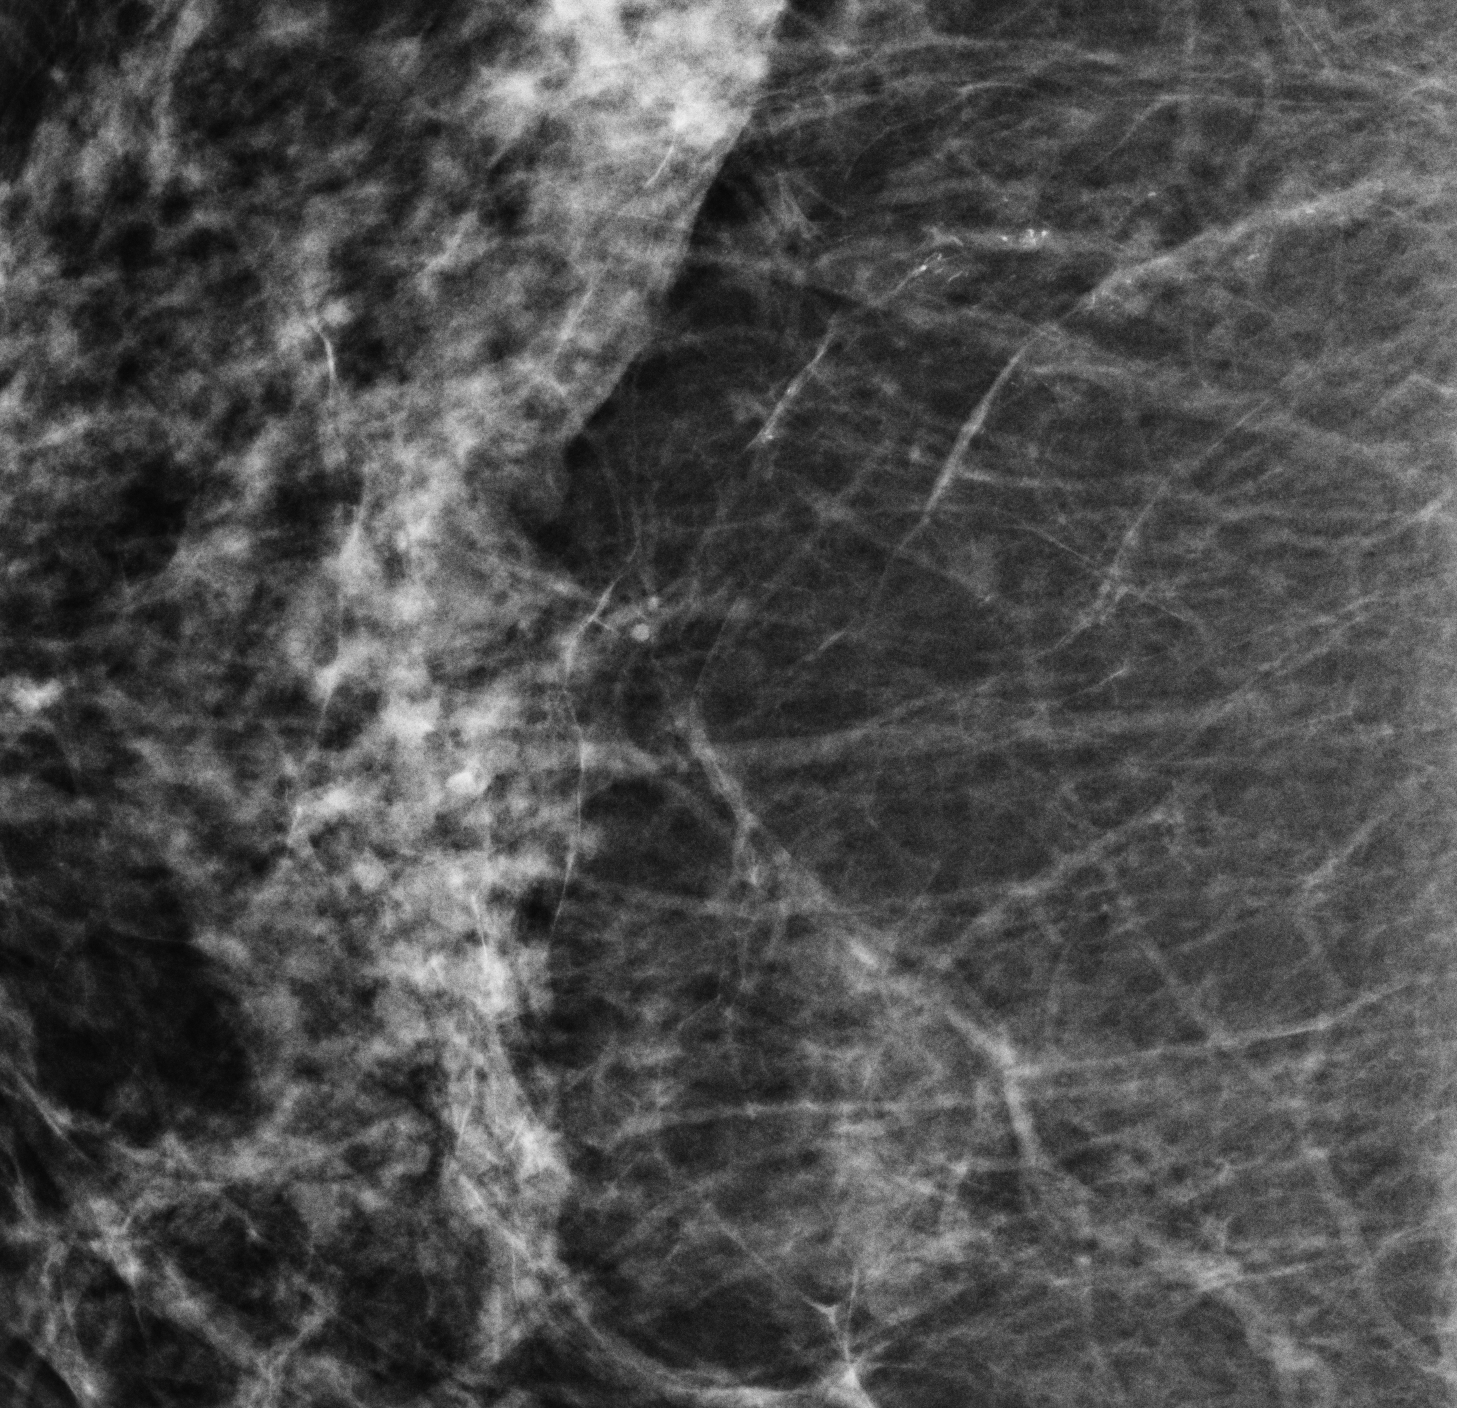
Cropped detail of a digital mammogram.
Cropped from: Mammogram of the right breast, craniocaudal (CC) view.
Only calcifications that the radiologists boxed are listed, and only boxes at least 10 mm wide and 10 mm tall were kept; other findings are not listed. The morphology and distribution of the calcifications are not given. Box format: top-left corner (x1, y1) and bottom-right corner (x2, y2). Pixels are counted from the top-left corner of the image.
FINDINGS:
Calcifications are marked (one box): (x1=863, y1=160, x2=1358, y2=353).